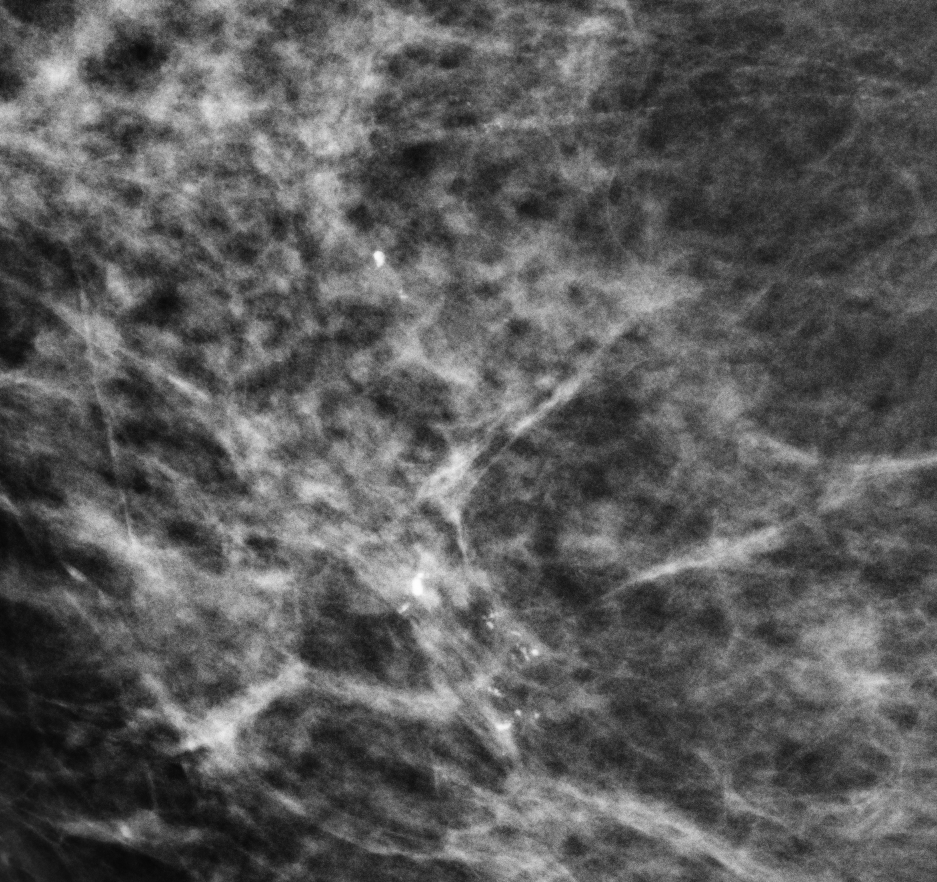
This image is cropped from a mammogram.
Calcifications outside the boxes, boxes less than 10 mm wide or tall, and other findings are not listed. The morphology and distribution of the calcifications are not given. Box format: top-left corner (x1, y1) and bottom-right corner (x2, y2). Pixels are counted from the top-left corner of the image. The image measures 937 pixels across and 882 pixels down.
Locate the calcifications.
Calcifications are marked (one box): (x1=399, y1=551, x2=576, y2=785).